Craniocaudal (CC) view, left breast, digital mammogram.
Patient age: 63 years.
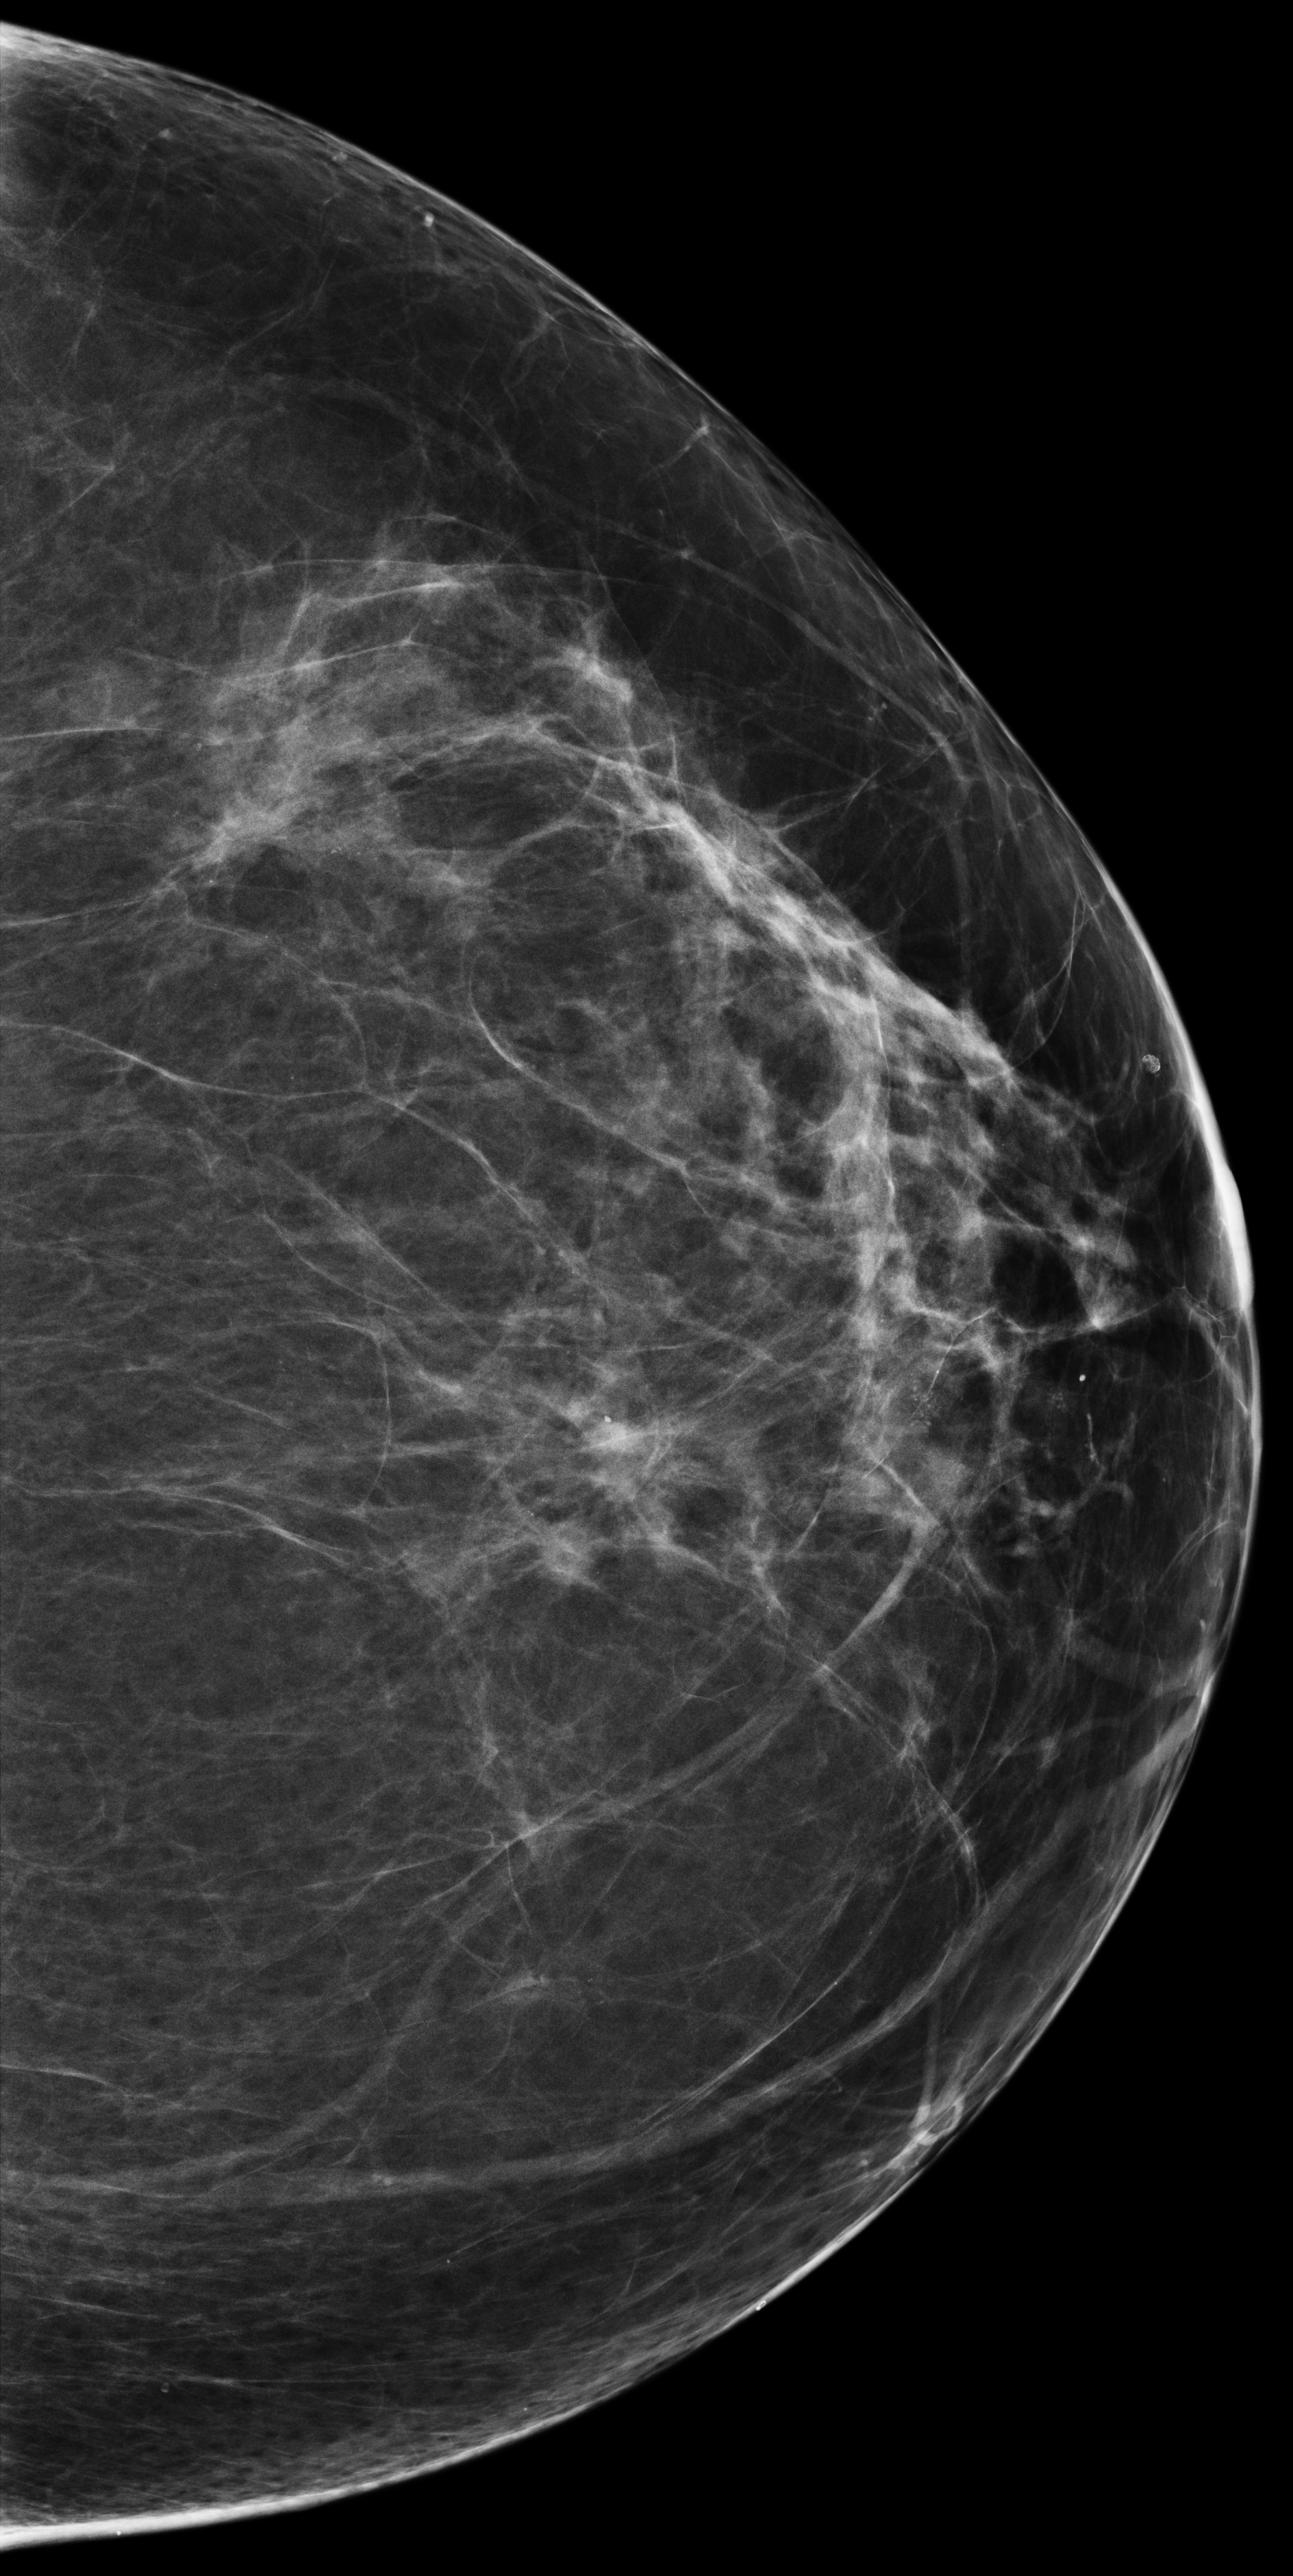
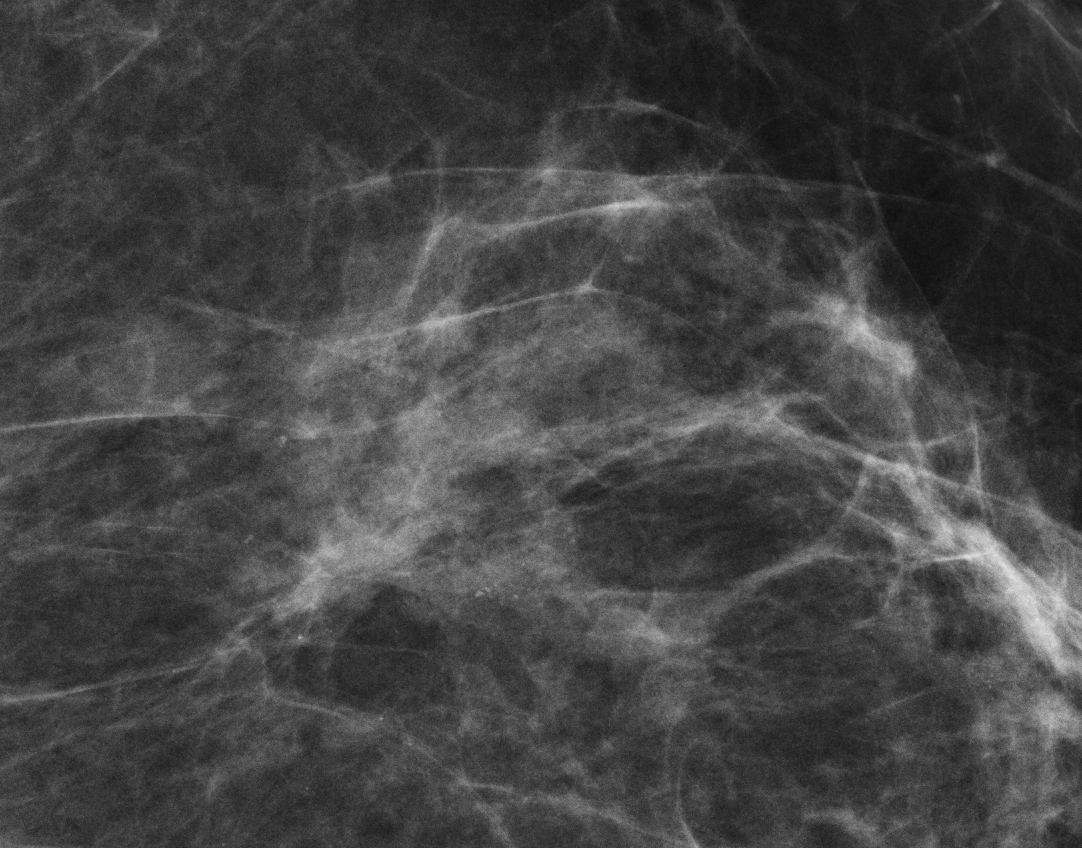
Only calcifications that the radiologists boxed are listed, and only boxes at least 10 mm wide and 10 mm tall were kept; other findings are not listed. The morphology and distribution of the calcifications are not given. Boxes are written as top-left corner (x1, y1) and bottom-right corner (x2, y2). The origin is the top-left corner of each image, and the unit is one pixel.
Calcifications are marked in image 1 (one box): {"x1": 179, "y1": 573, "x2": 542, "y2": 937}.
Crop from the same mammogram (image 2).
Calcifications are marked in image 2 (one box): {"x1": 253, "y1": 188, "x2": 784, "y2": 719}.